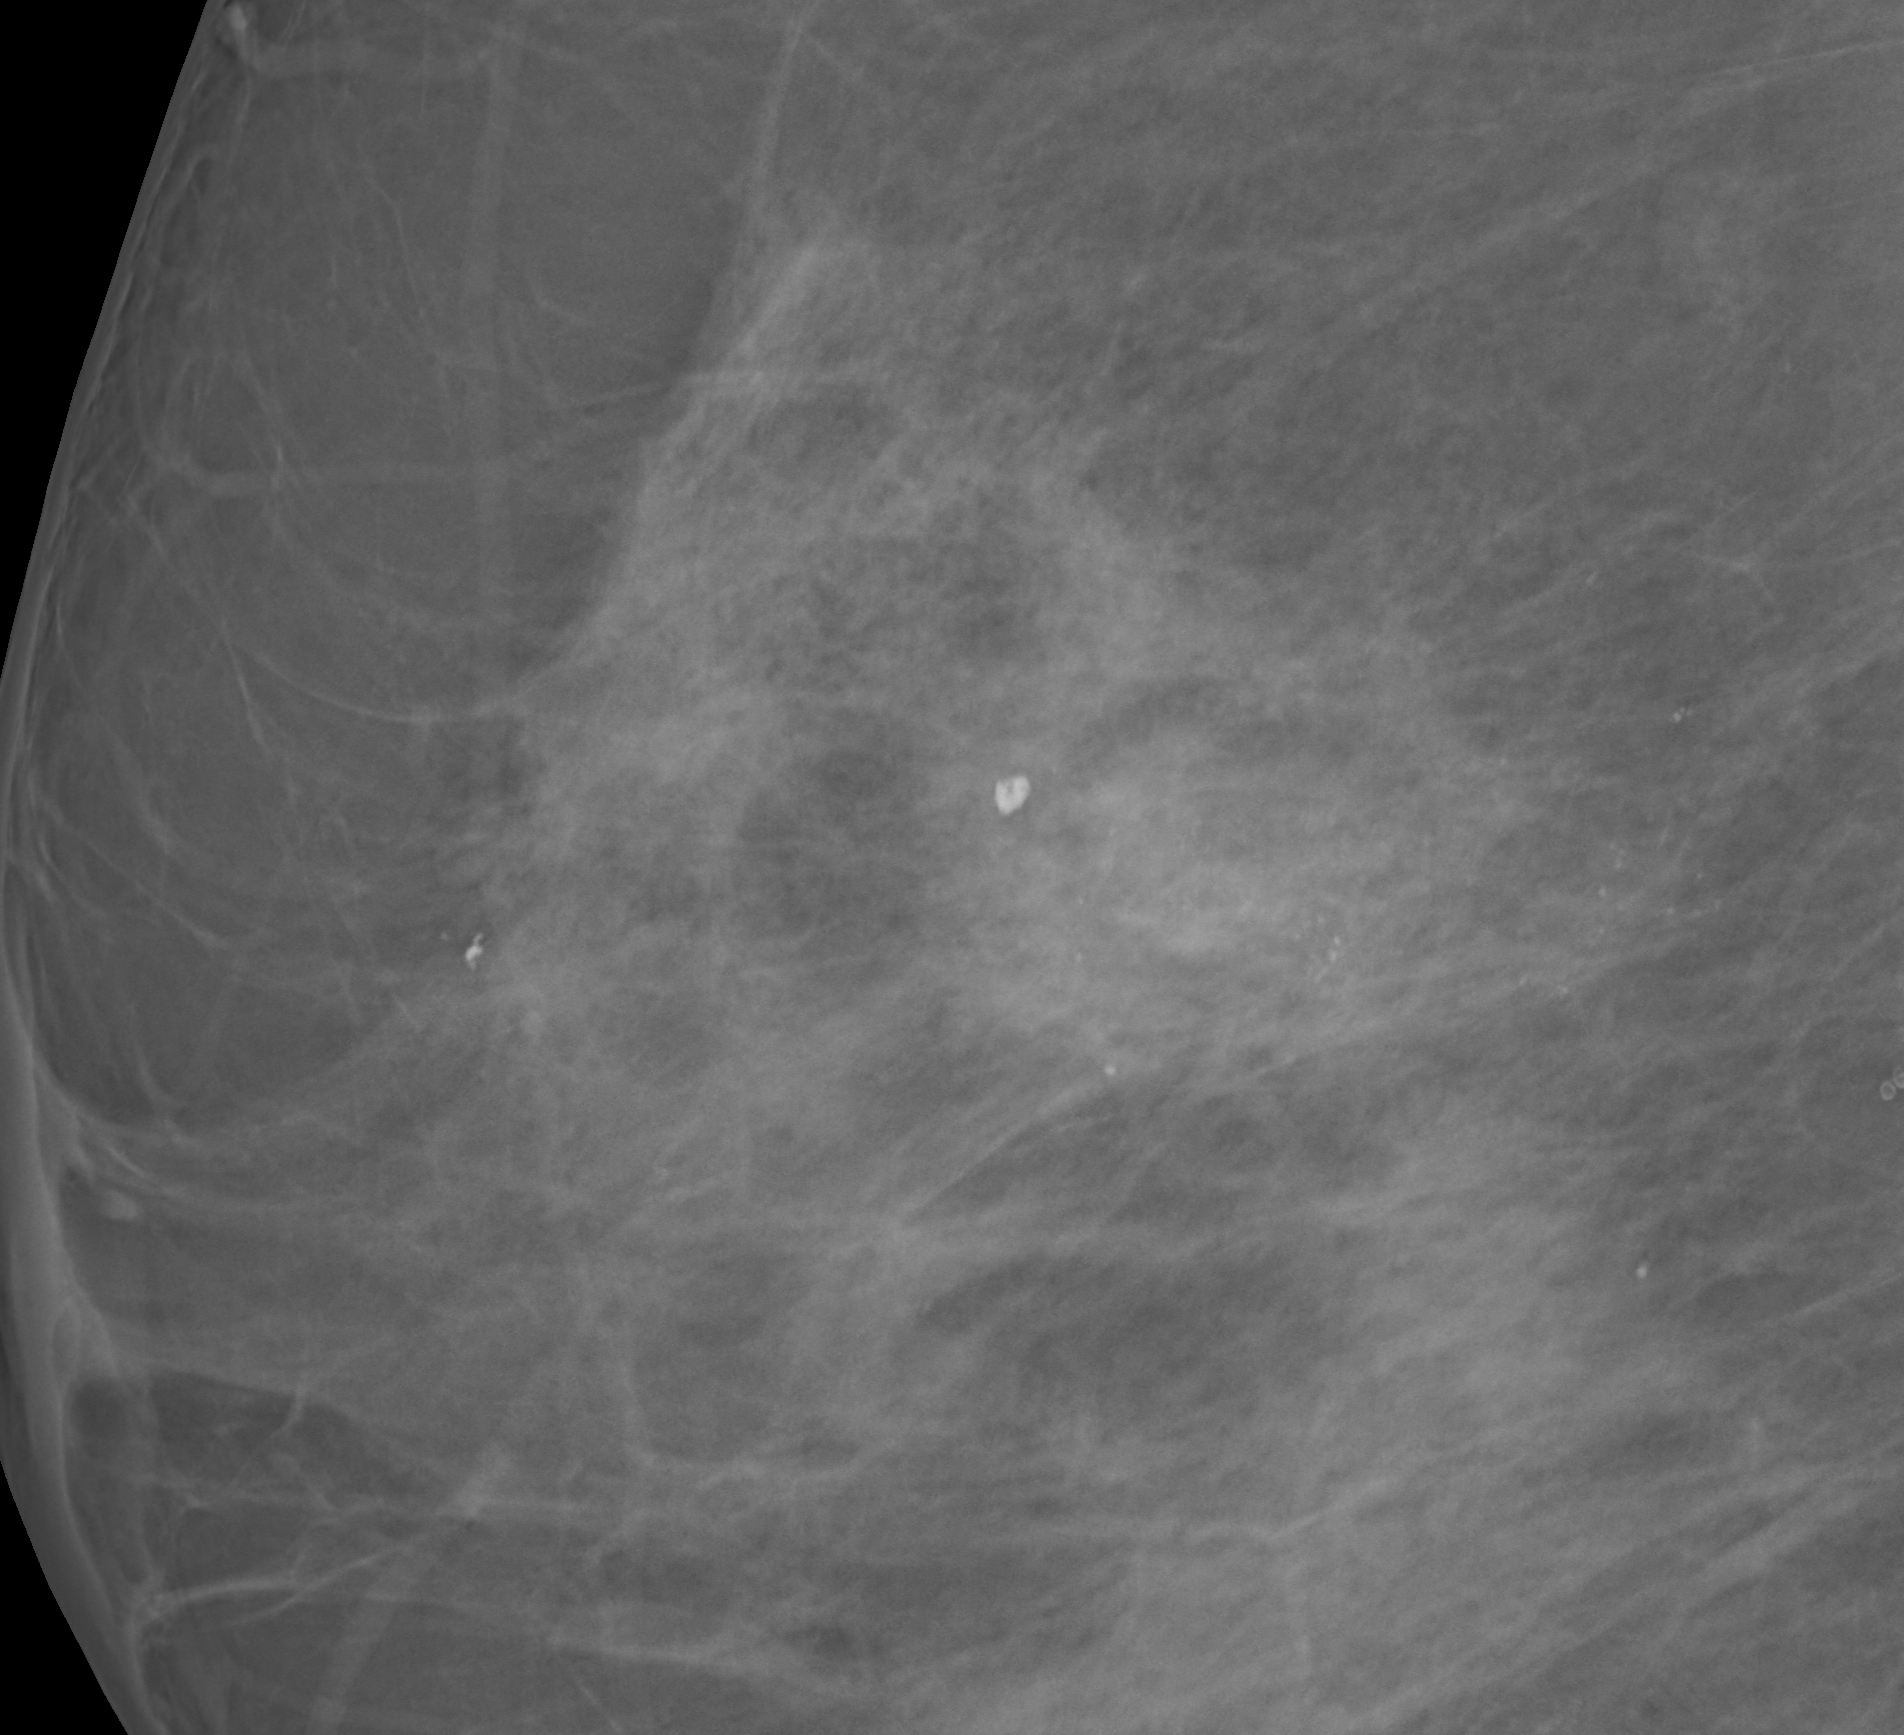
Part of a mammogram, cropped from the full view.
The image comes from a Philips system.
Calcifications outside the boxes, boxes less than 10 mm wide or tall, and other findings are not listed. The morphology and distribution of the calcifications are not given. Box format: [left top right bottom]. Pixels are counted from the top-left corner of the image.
Marked calcifications: [1083 669 1796 1087]